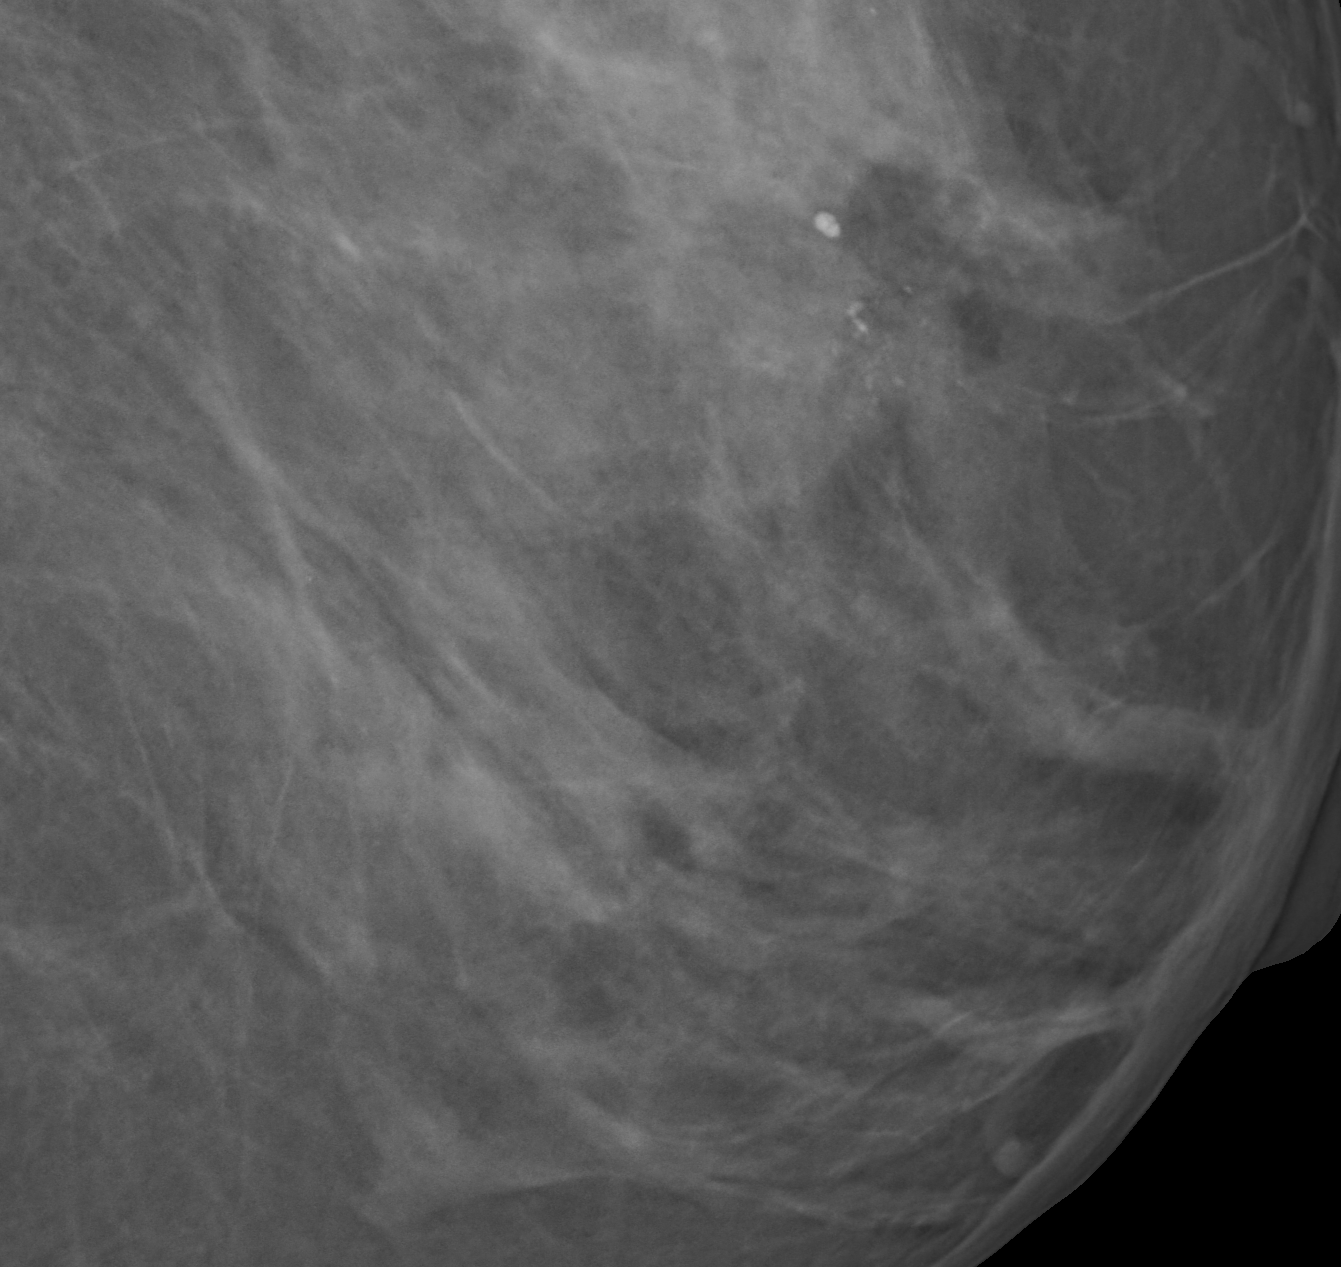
Part of a mammogram, cropped from the full view.
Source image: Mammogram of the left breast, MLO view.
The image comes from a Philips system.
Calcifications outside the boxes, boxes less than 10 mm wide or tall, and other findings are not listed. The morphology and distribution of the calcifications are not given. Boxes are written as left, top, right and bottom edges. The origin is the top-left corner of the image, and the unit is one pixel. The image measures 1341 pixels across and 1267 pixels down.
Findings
Calcifications are marked (one box): (left=734, top=229, right=1104, bottom=440).